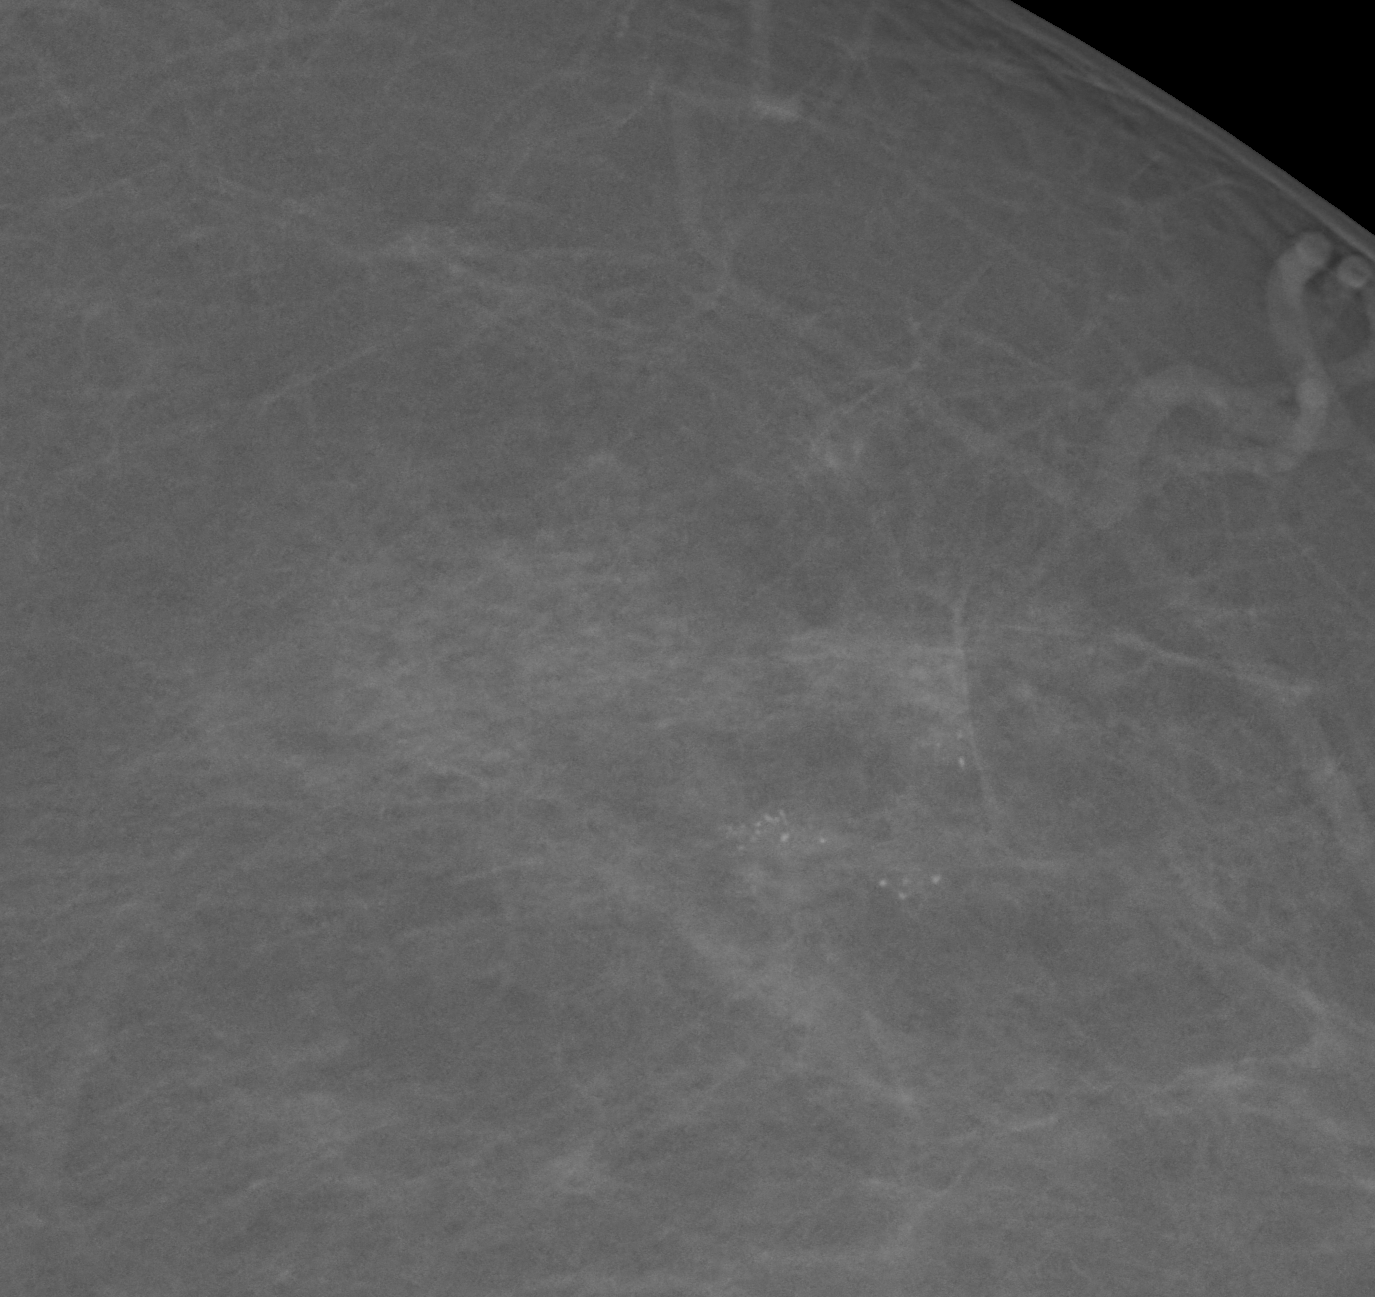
Part of a mammogram, cropped from the full view.
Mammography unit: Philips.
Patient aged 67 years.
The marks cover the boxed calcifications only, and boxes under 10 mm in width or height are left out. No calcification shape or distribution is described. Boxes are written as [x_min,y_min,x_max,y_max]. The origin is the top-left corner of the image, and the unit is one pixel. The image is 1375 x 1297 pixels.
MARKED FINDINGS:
The radiologists marked microcalcifications: [686,719,1010,951].